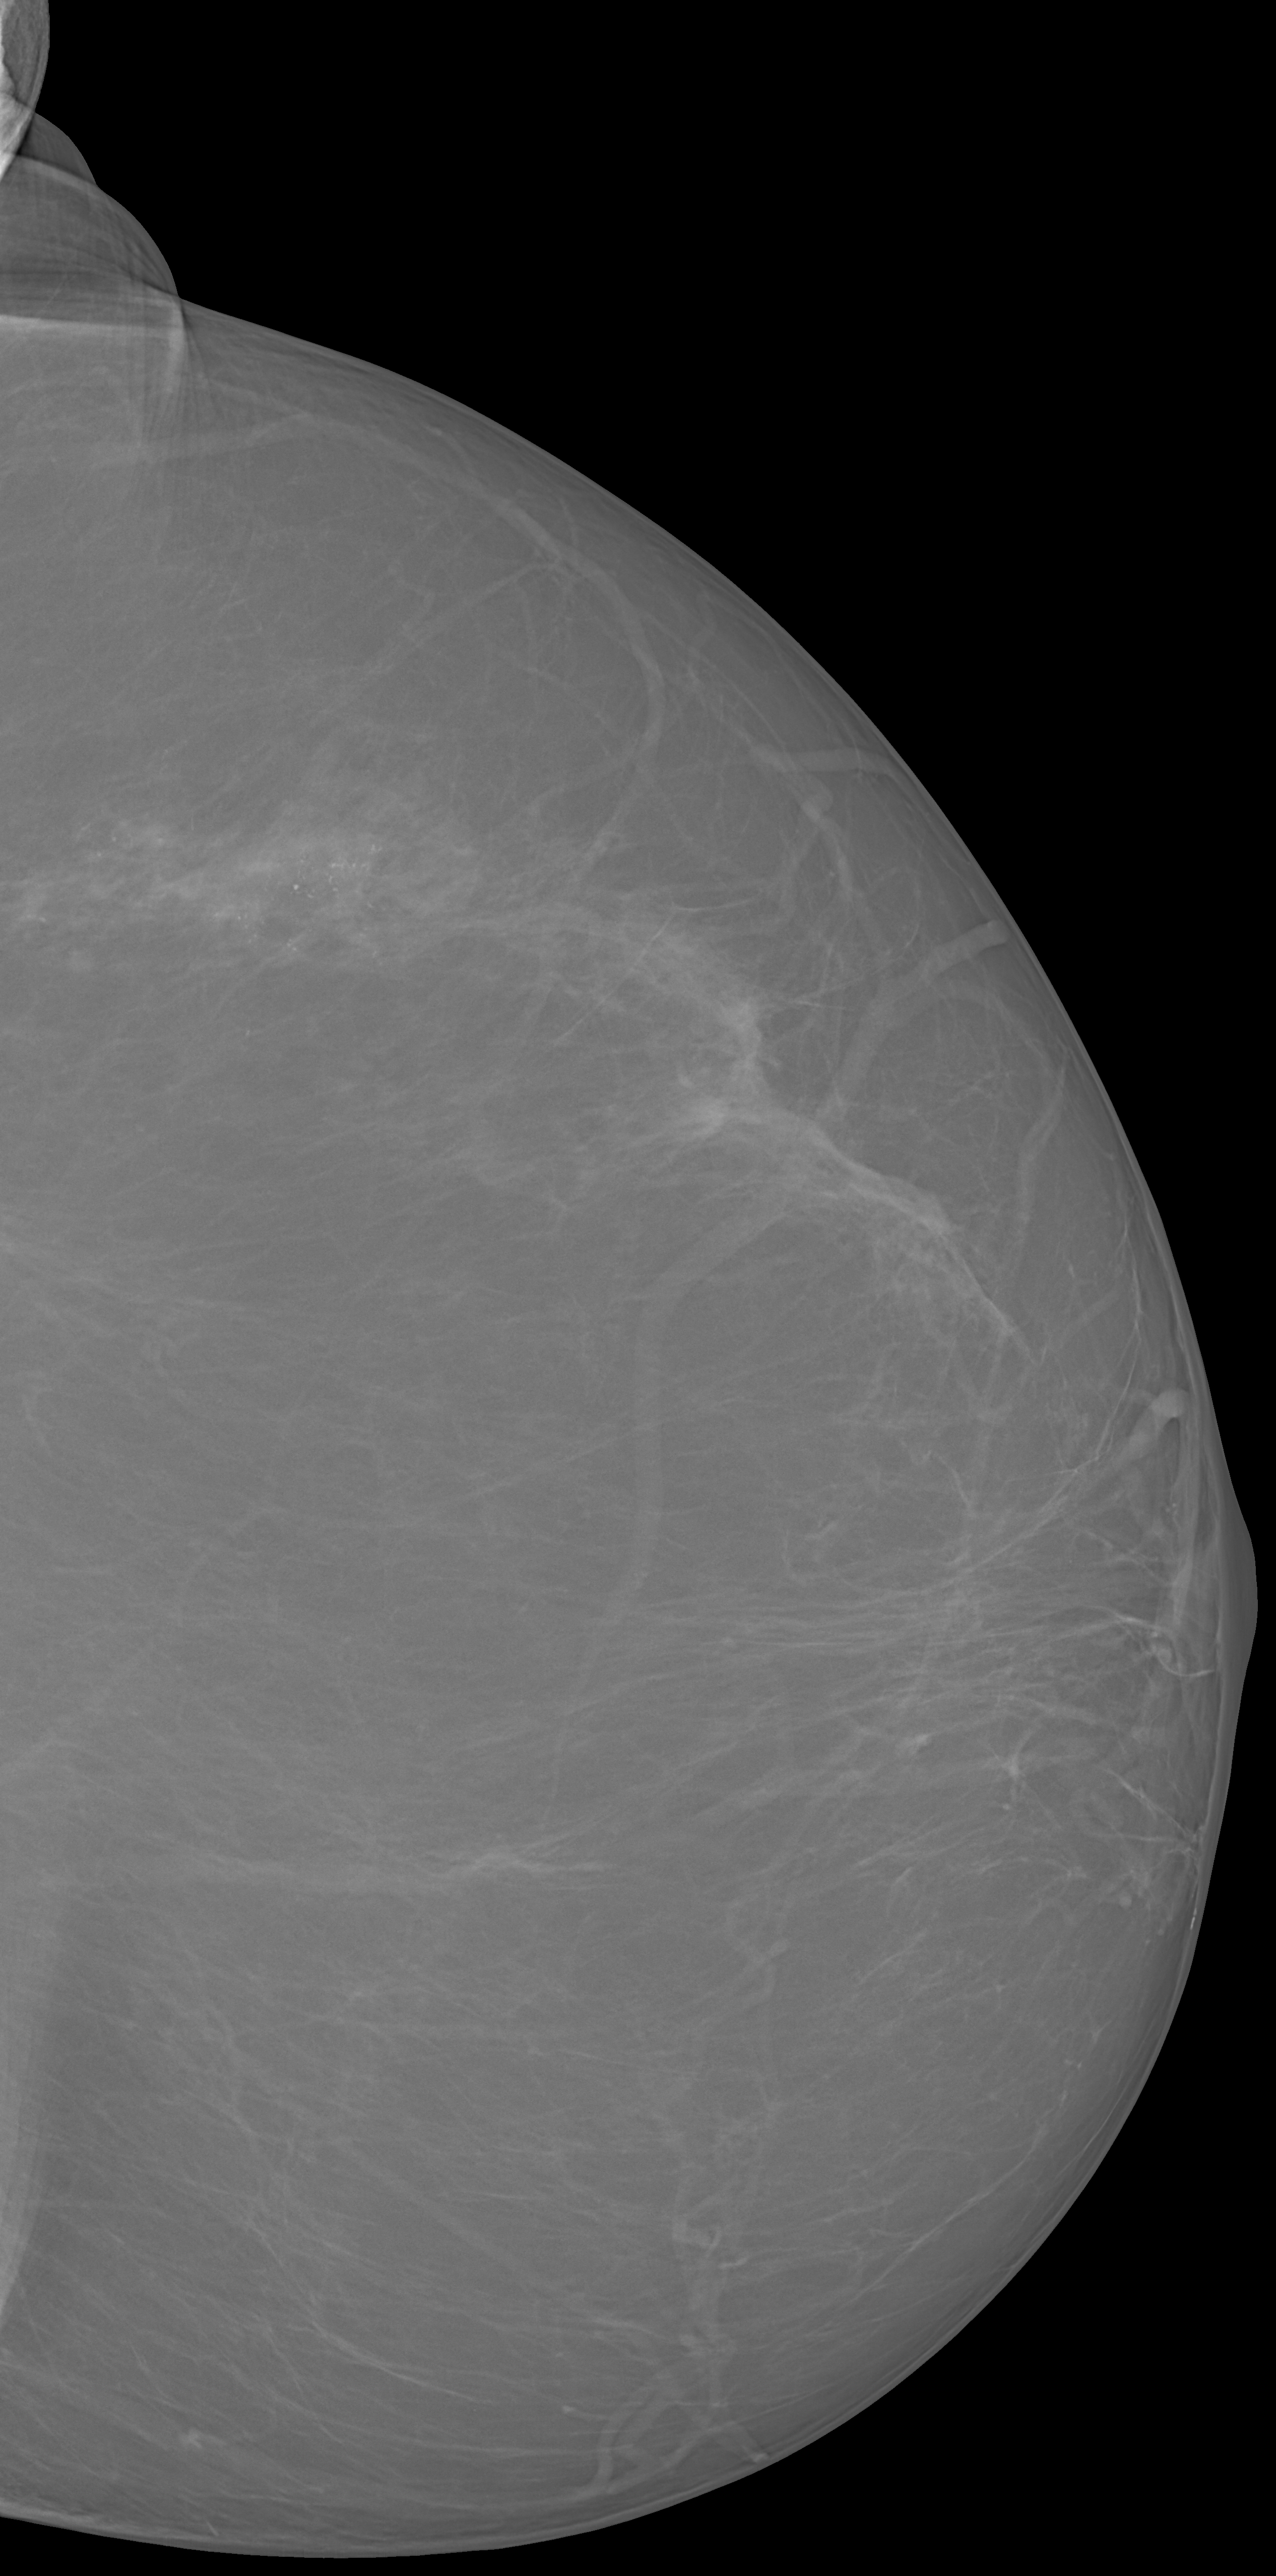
Mammogram of the left breast, craniocaudal view.
The image comes from a Philips system.
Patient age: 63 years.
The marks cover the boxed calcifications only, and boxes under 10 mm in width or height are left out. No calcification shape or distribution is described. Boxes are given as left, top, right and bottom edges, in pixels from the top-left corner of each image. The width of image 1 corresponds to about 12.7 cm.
Microcalcifications are marked in image 1 (one box): {"left": 82, "top": 814, "right": 427, "bottom": 980}.
The box measures about 34 x 16 mm (width x height).
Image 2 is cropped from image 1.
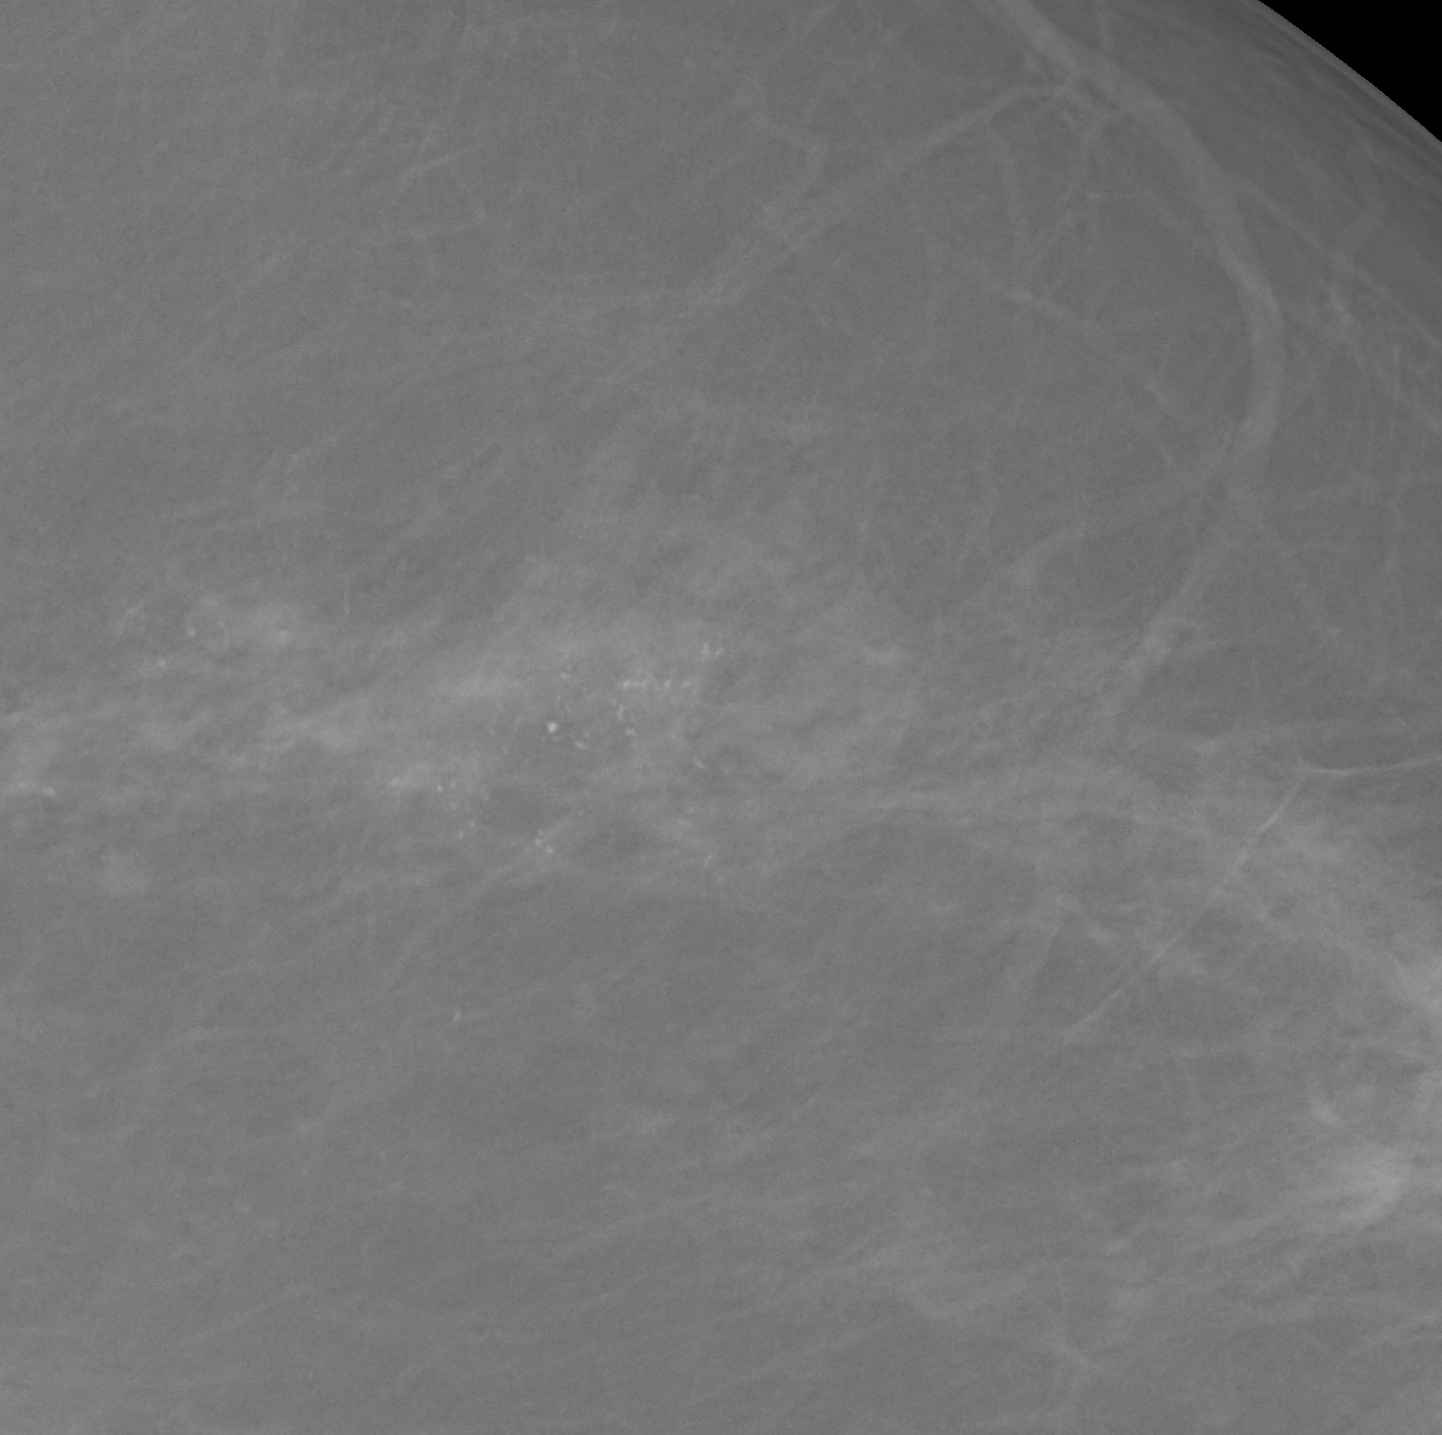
Within this crop (image 2) the box around the marked calcifications lies at {"left": 128, "top": 582, "right": 812, "bottom": 911}.